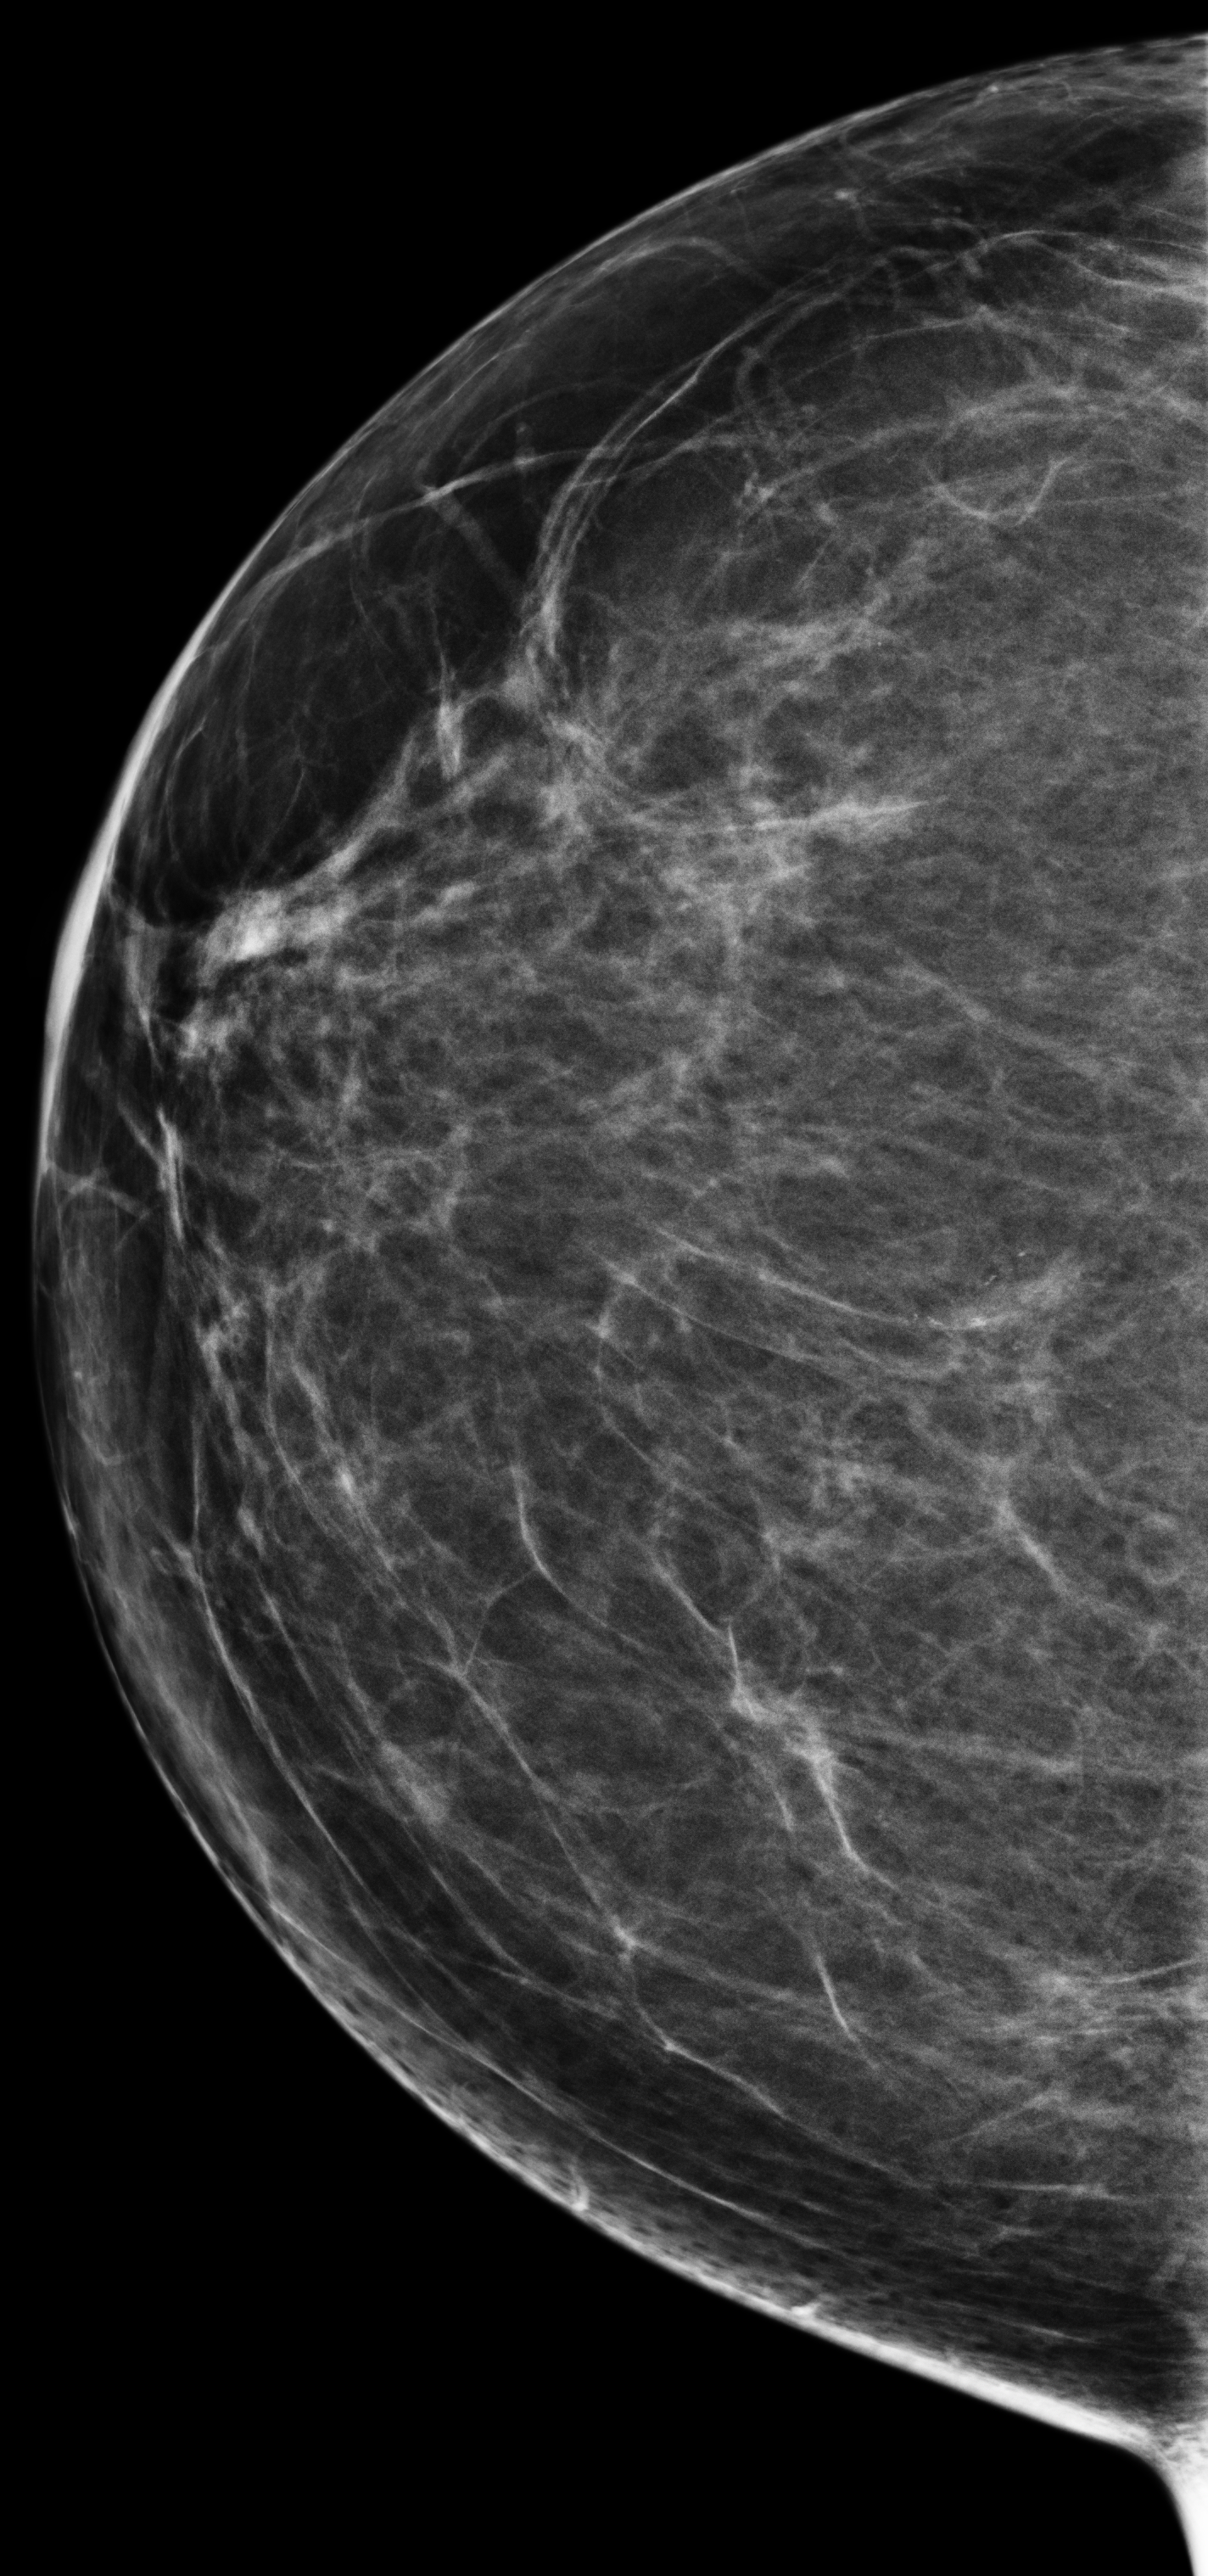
This is the CC view of the right breast.
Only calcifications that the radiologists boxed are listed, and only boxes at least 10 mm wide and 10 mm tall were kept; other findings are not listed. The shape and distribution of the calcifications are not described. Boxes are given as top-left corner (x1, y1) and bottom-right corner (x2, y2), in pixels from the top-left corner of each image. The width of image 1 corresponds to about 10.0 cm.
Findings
The radiologists marked calcifications in image 1: {"x1": 912, "y1": 1237, "x2": 1160, "y2": 1422}.
The box measures about 20 x 15 mm (width x height).
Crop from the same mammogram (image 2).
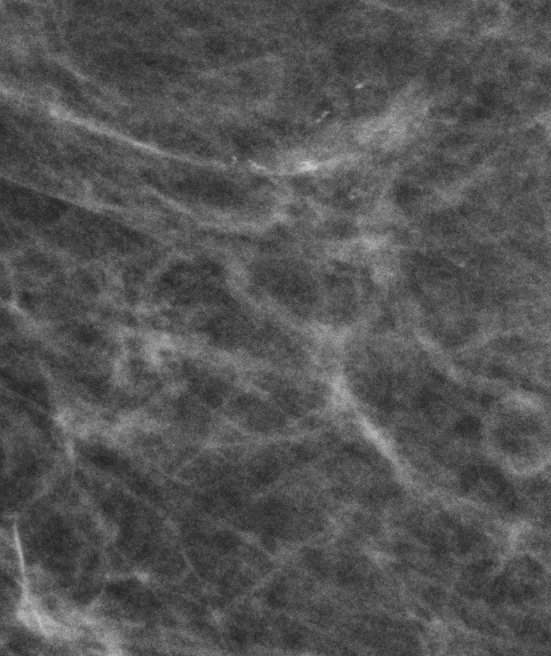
The marked calcifications lie within {"x1": 230, "y1": 66, "x2": 522, "y2": 284} in image 2.